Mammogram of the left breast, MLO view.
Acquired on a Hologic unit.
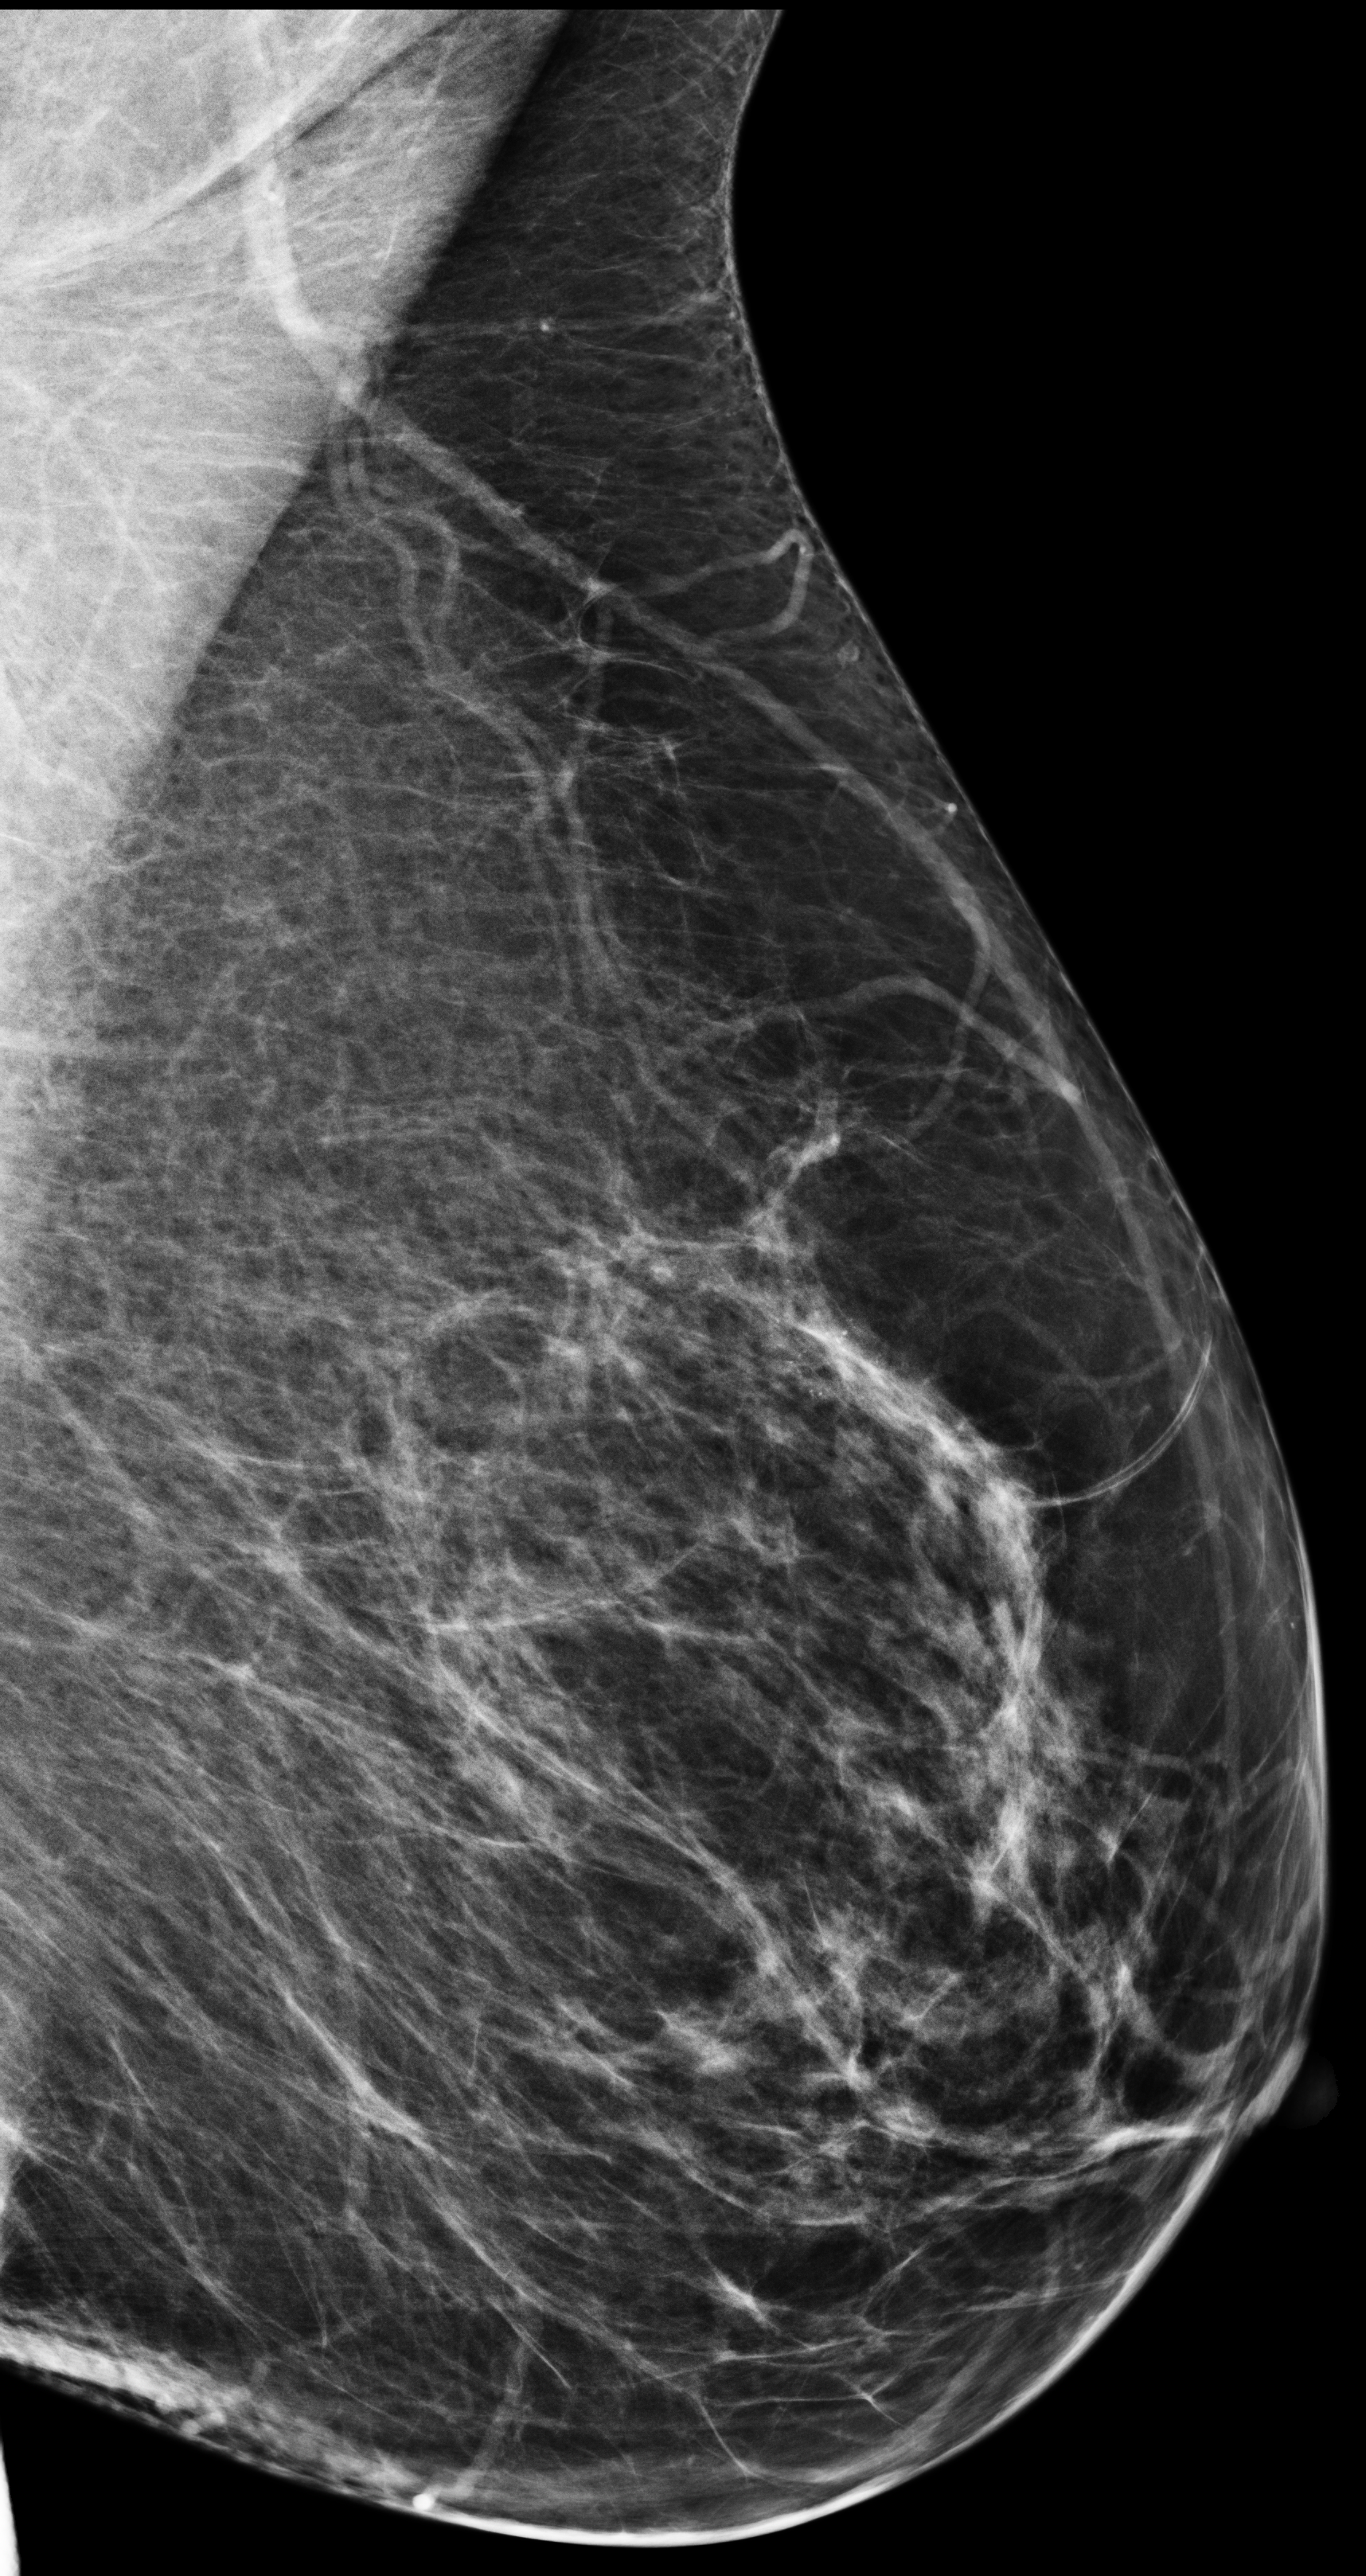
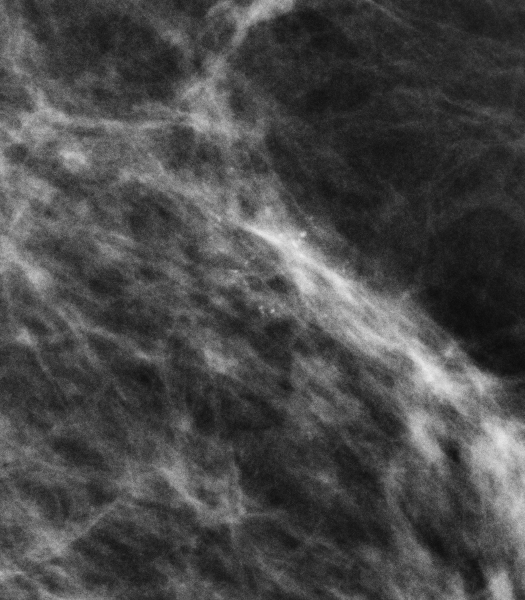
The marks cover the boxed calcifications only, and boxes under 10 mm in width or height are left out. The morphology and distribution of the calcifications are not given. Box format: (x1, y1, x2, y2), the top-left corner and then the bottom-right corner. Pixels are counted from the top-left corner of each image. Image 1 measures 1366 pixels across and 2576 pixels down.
Microcalcifications are marked in image 1 (one box): (750, 1263, 912, 1422).
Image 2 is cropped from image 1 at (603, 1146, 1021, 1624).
In image 2, the box around the marked calcifications lies at (184, 147, 388, 346).